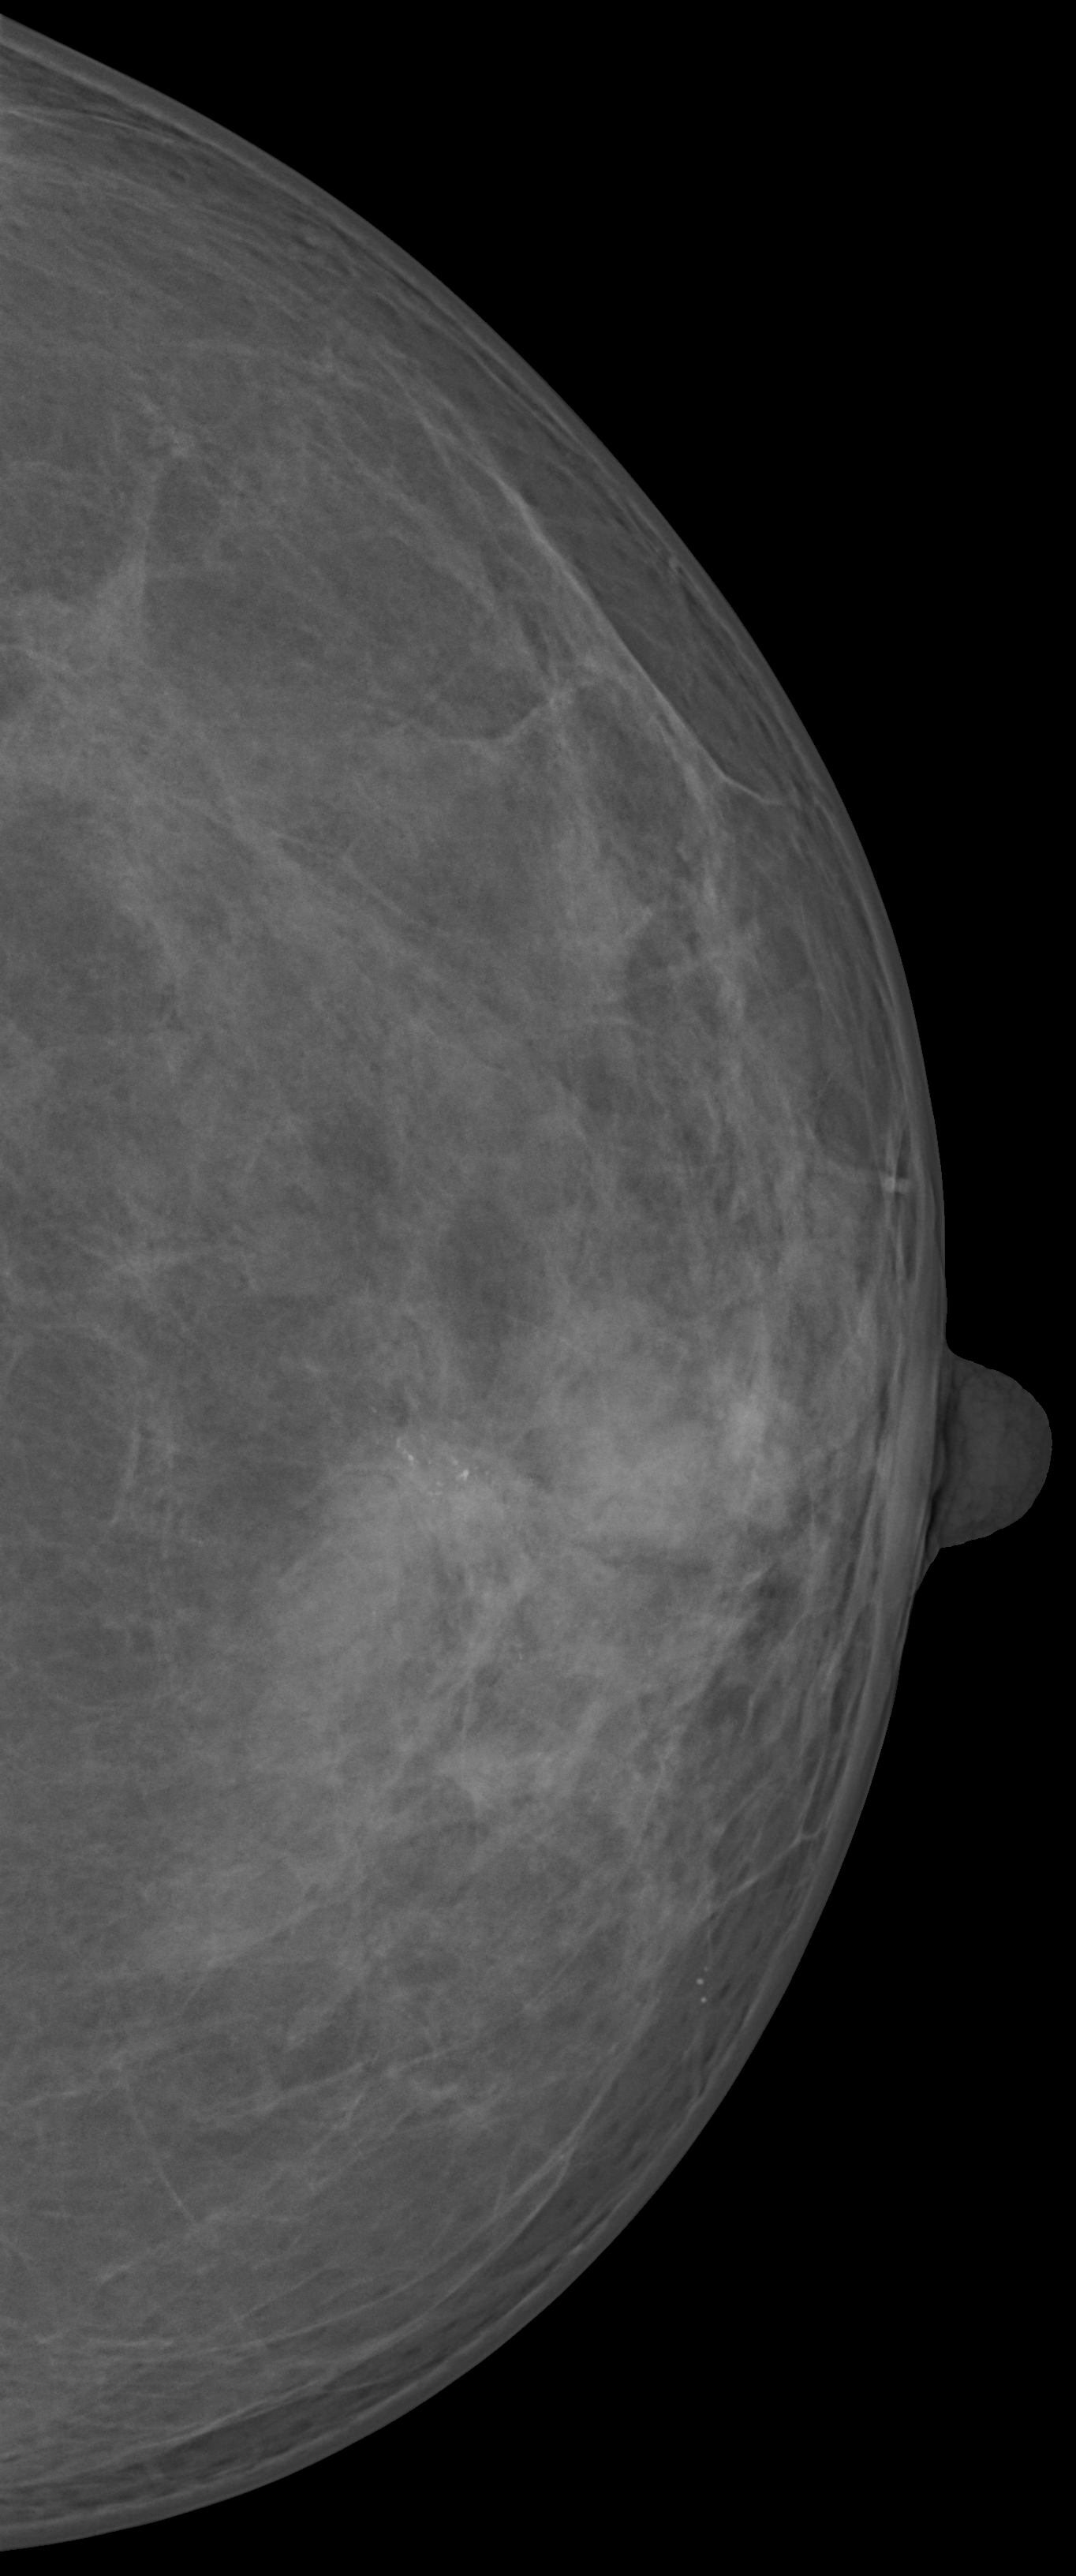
Digital mammography, left breast, craniocaudal projection.
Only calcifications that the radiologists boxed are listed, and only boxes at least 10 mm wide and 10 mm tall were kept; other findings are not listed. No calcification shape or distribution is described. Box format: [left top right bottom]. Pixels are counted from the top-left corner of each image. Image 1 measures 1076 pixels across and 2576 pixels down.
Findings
Marked in image 1: microcalcifications, at [346 1388 737 1762].
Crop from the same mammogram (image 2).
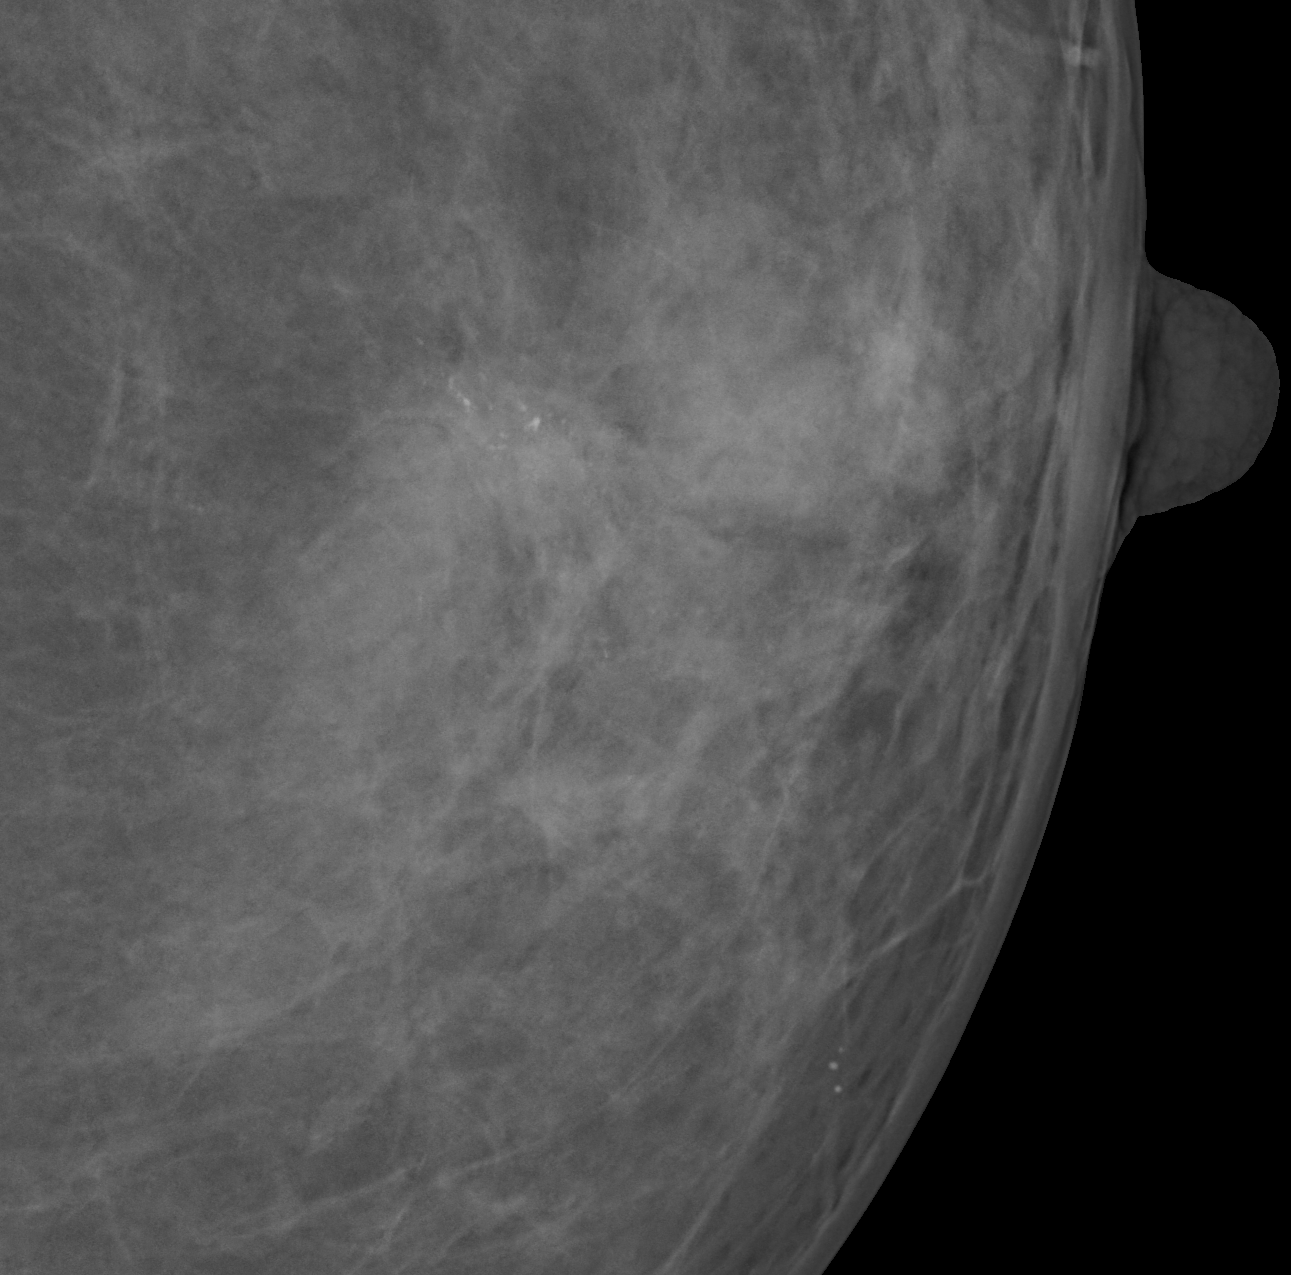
Microcalcifications are marked in image 2 (one box): [385 314 880 787].